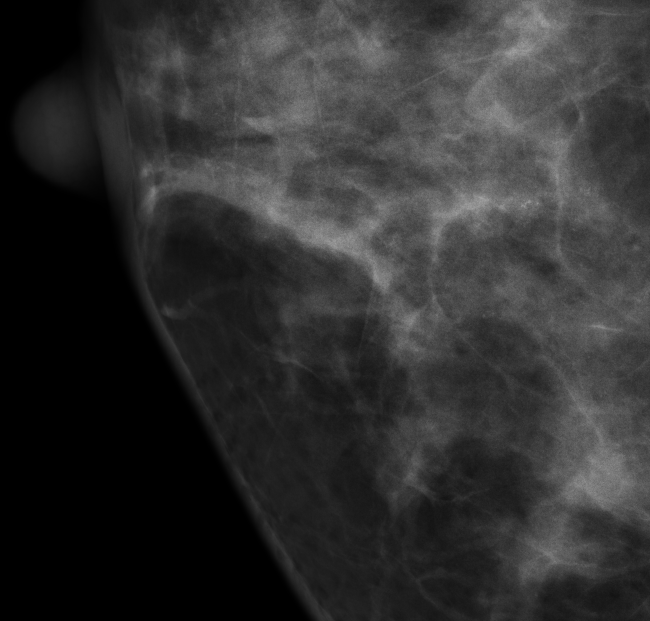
Part of a mammogram, cropped from the full view.
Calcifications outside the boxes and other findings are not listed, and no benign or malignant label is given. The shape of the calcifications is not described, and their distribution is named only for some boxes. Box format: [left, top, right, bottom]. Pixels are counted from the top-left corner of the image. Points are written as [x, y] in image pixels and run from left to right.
Marked: microcalcifications, at [469, 161, 578, 239].
4 individual microcalcifications are marked: [523, 205], [529, 201], [537, 203], [573, 229].